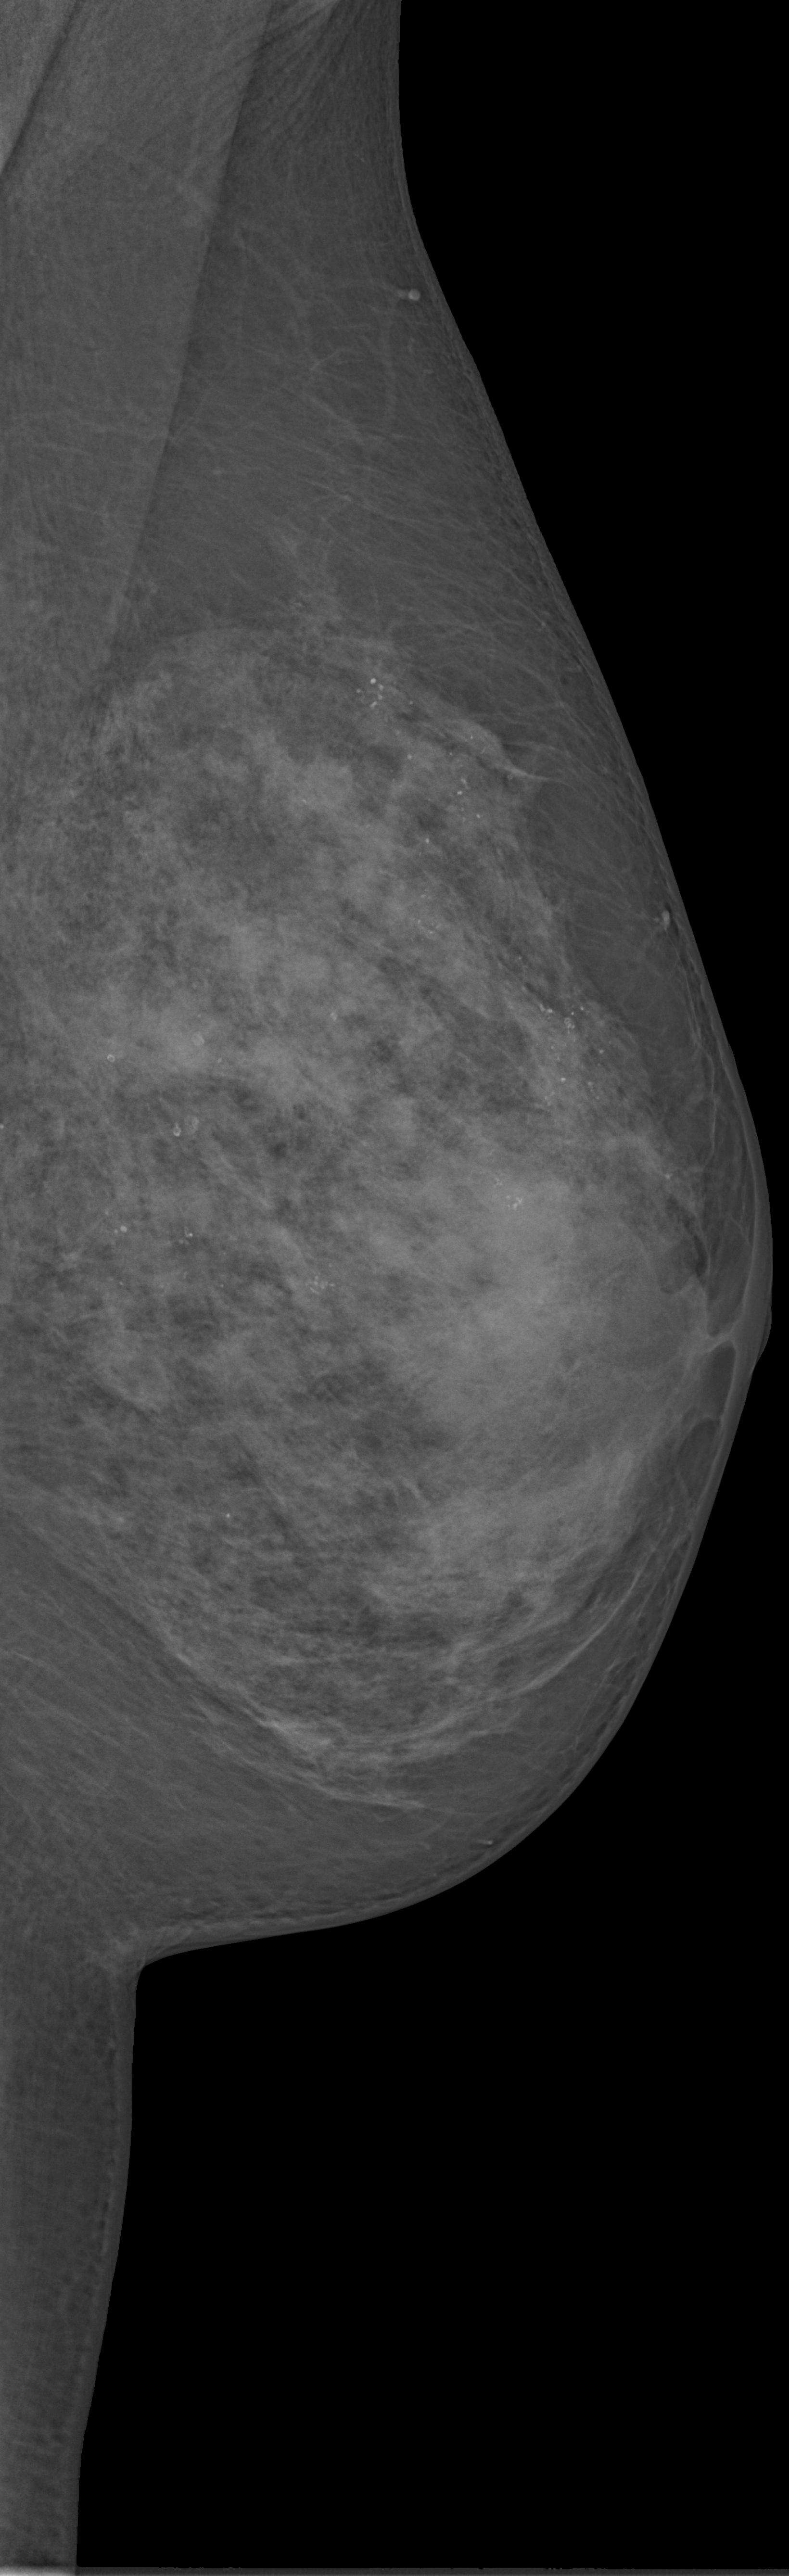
Mammogram of the left breast, MLO view.
Mammography unit: Philips.
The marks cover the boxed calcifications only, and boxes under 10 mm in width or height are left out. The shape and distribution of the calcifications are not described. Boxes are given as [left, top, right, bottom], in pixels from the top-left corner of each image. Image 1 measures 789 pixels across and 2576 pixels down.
Marked microcalcifications in image 1: [171, 647, 680, 1294]
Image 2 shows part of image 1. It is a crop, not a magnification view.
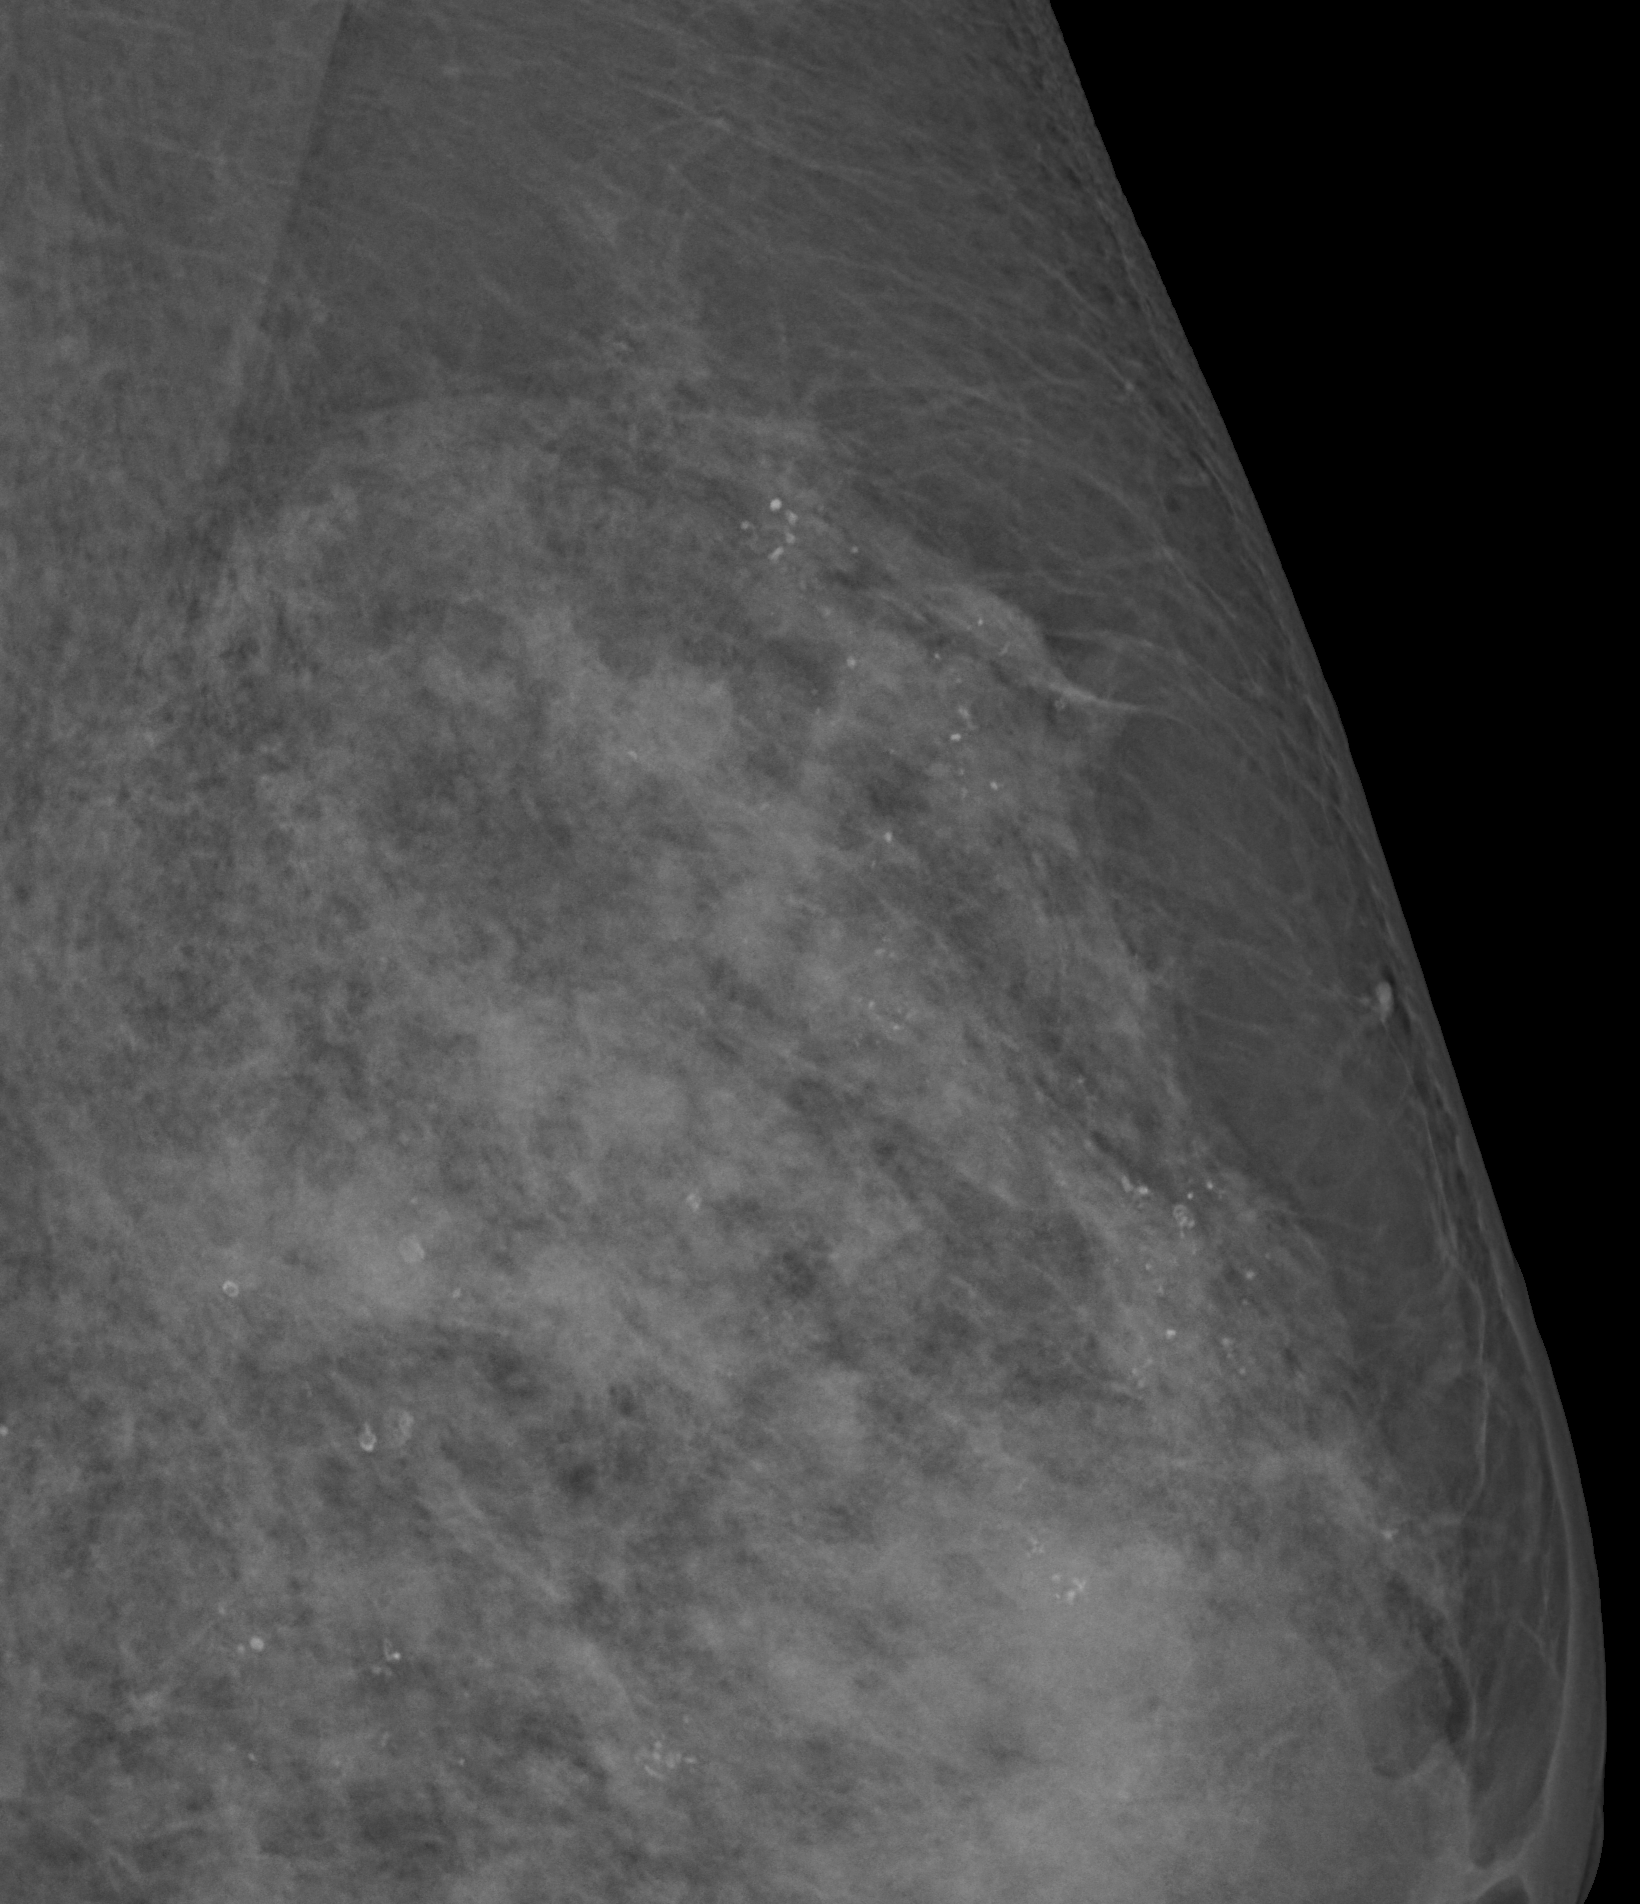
Marked microcalcifications in image 2: [355, 433, 1414, 1780]